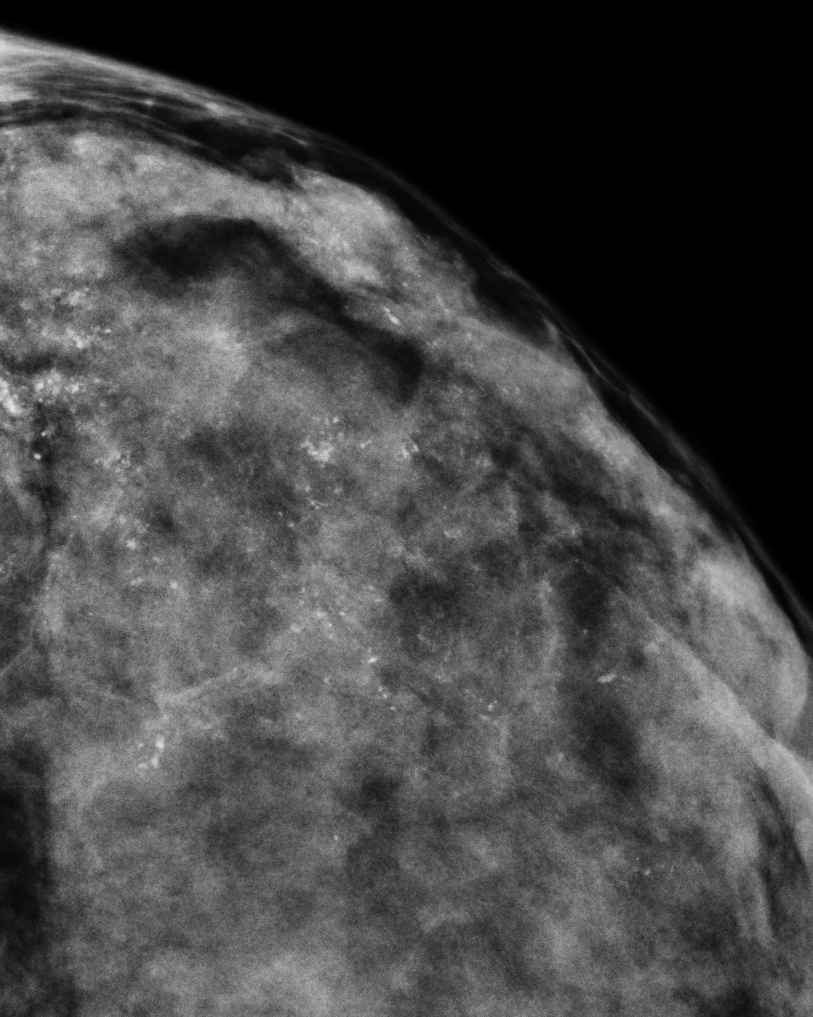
Part of a mammogram, cropped from the full view.
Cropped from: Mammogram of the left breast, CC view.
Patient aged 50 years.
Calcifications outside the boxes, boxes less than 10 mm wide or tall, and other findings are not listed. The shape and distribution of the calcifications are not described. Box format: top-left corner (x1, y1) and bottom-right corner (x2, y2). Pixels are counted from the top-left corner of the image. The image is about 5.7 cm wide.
Marked microcalcifications: (x1=0, y1=242, x2=167, y2=518); (x1=422, y1=586, x2=645, y2=760)
Box sizes (width x height): about 12 x 19 mm; 16 x 12 mm